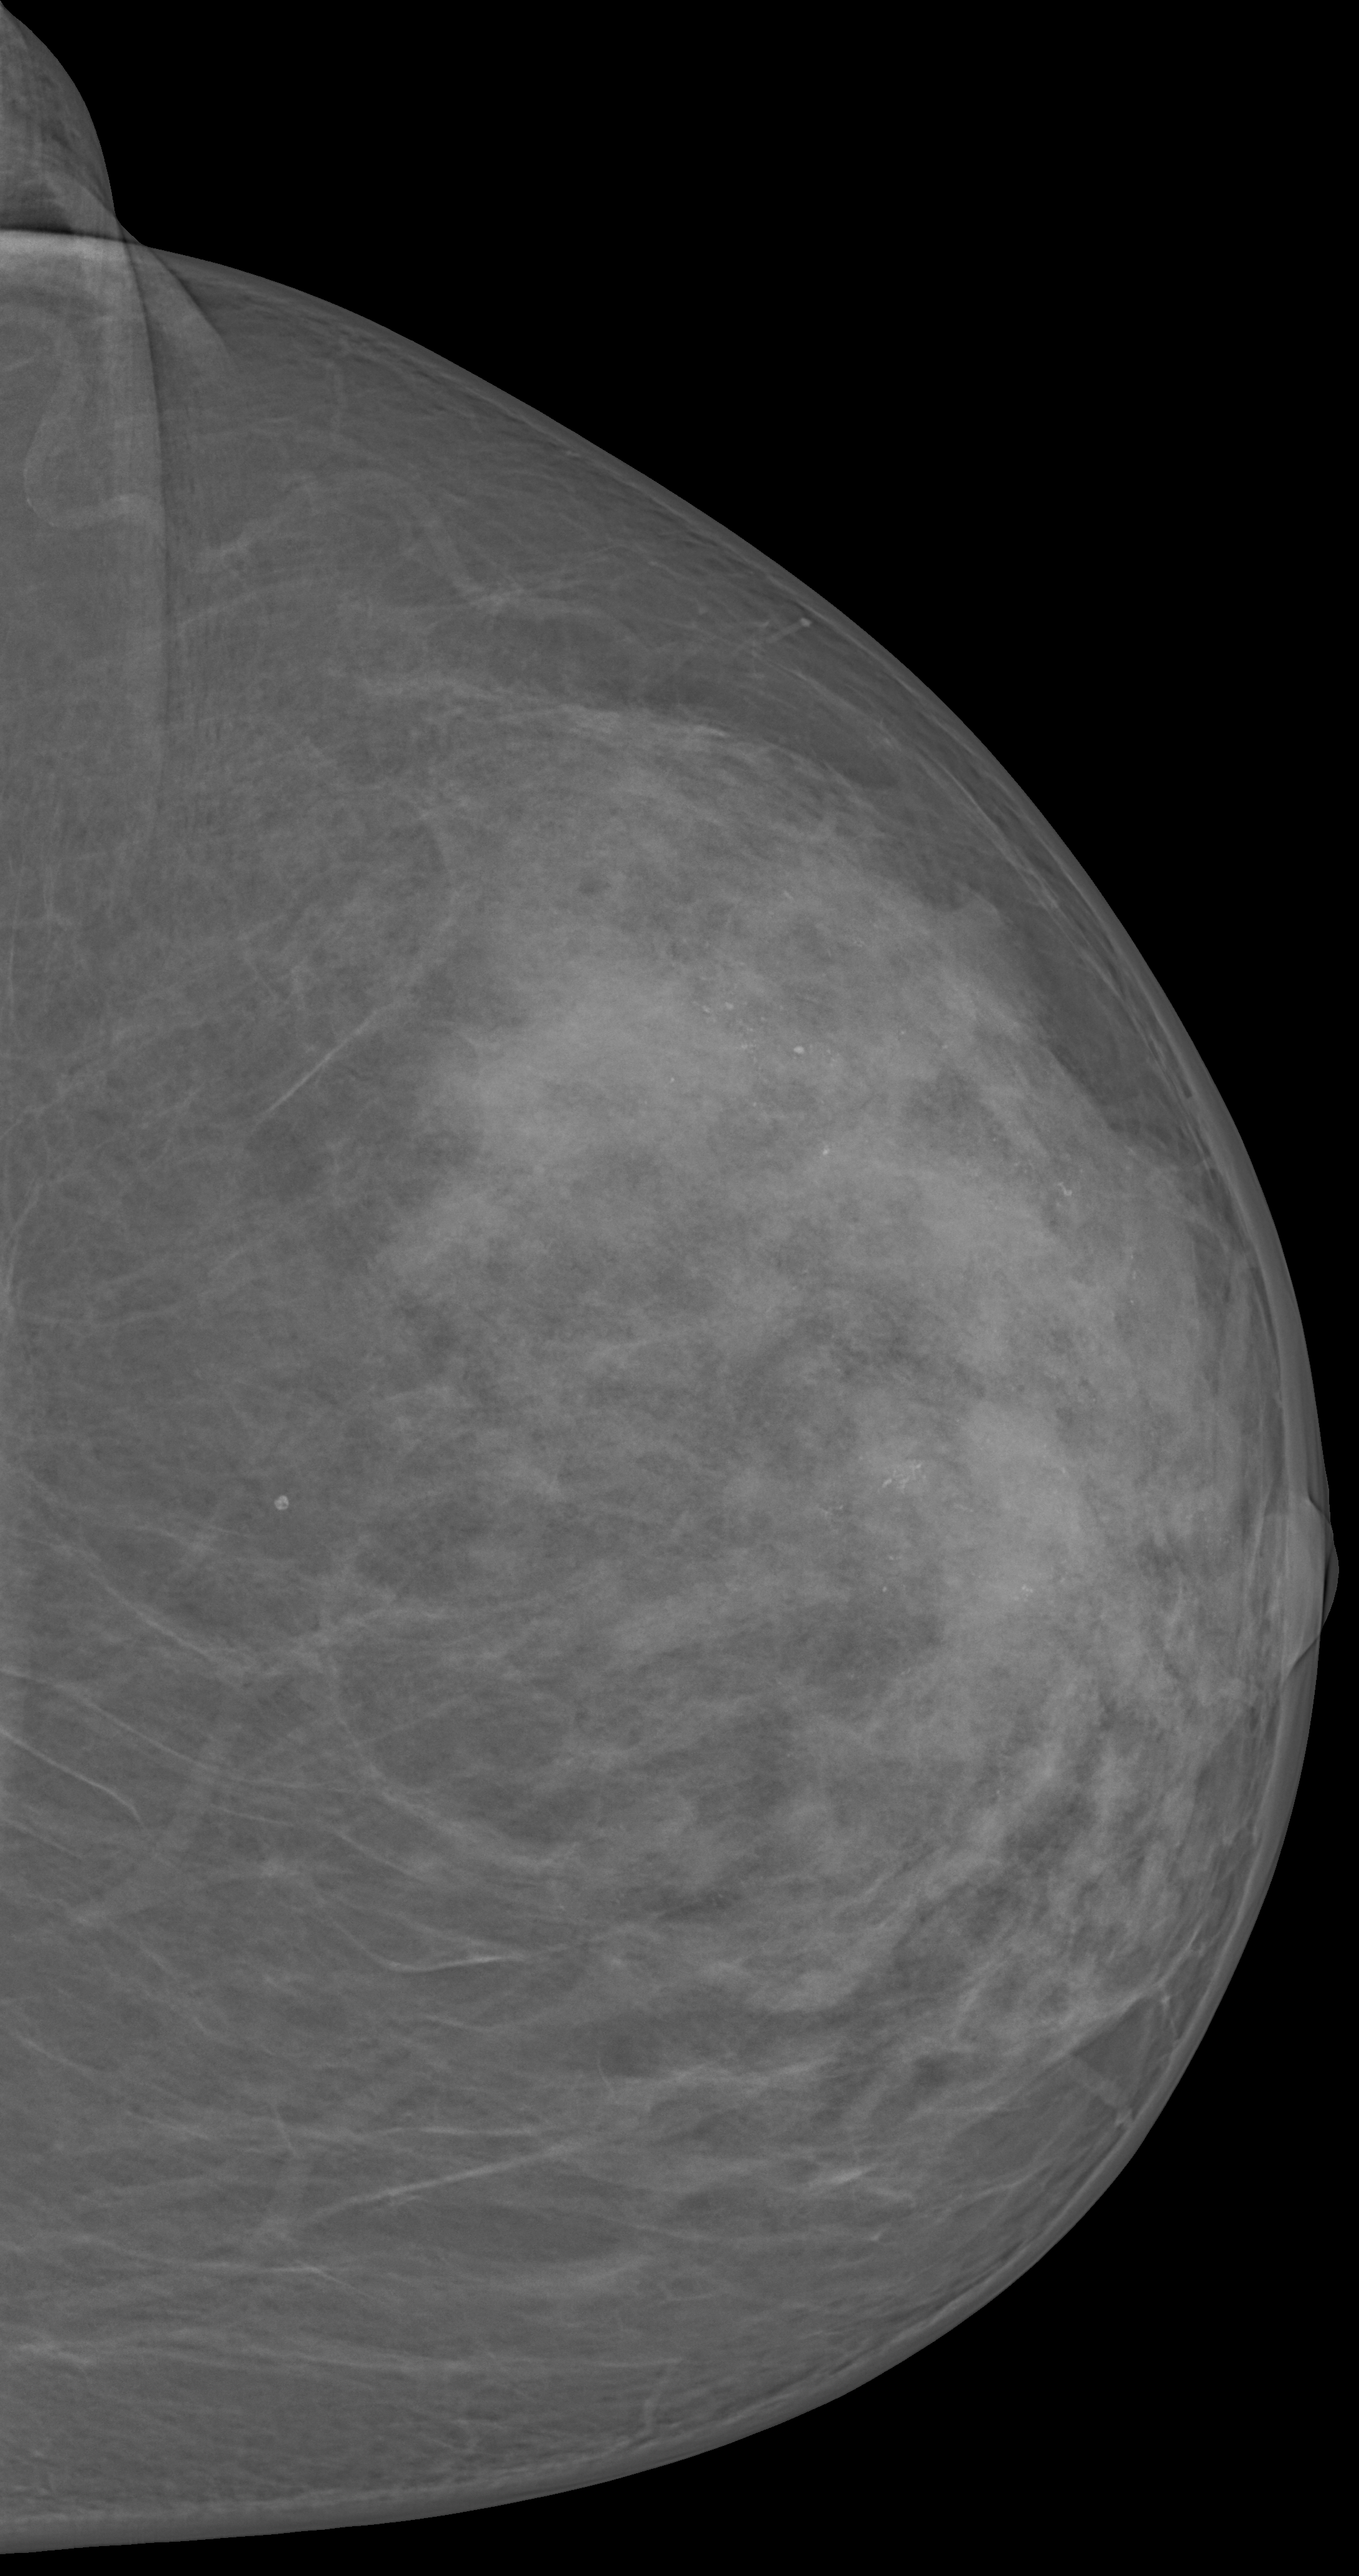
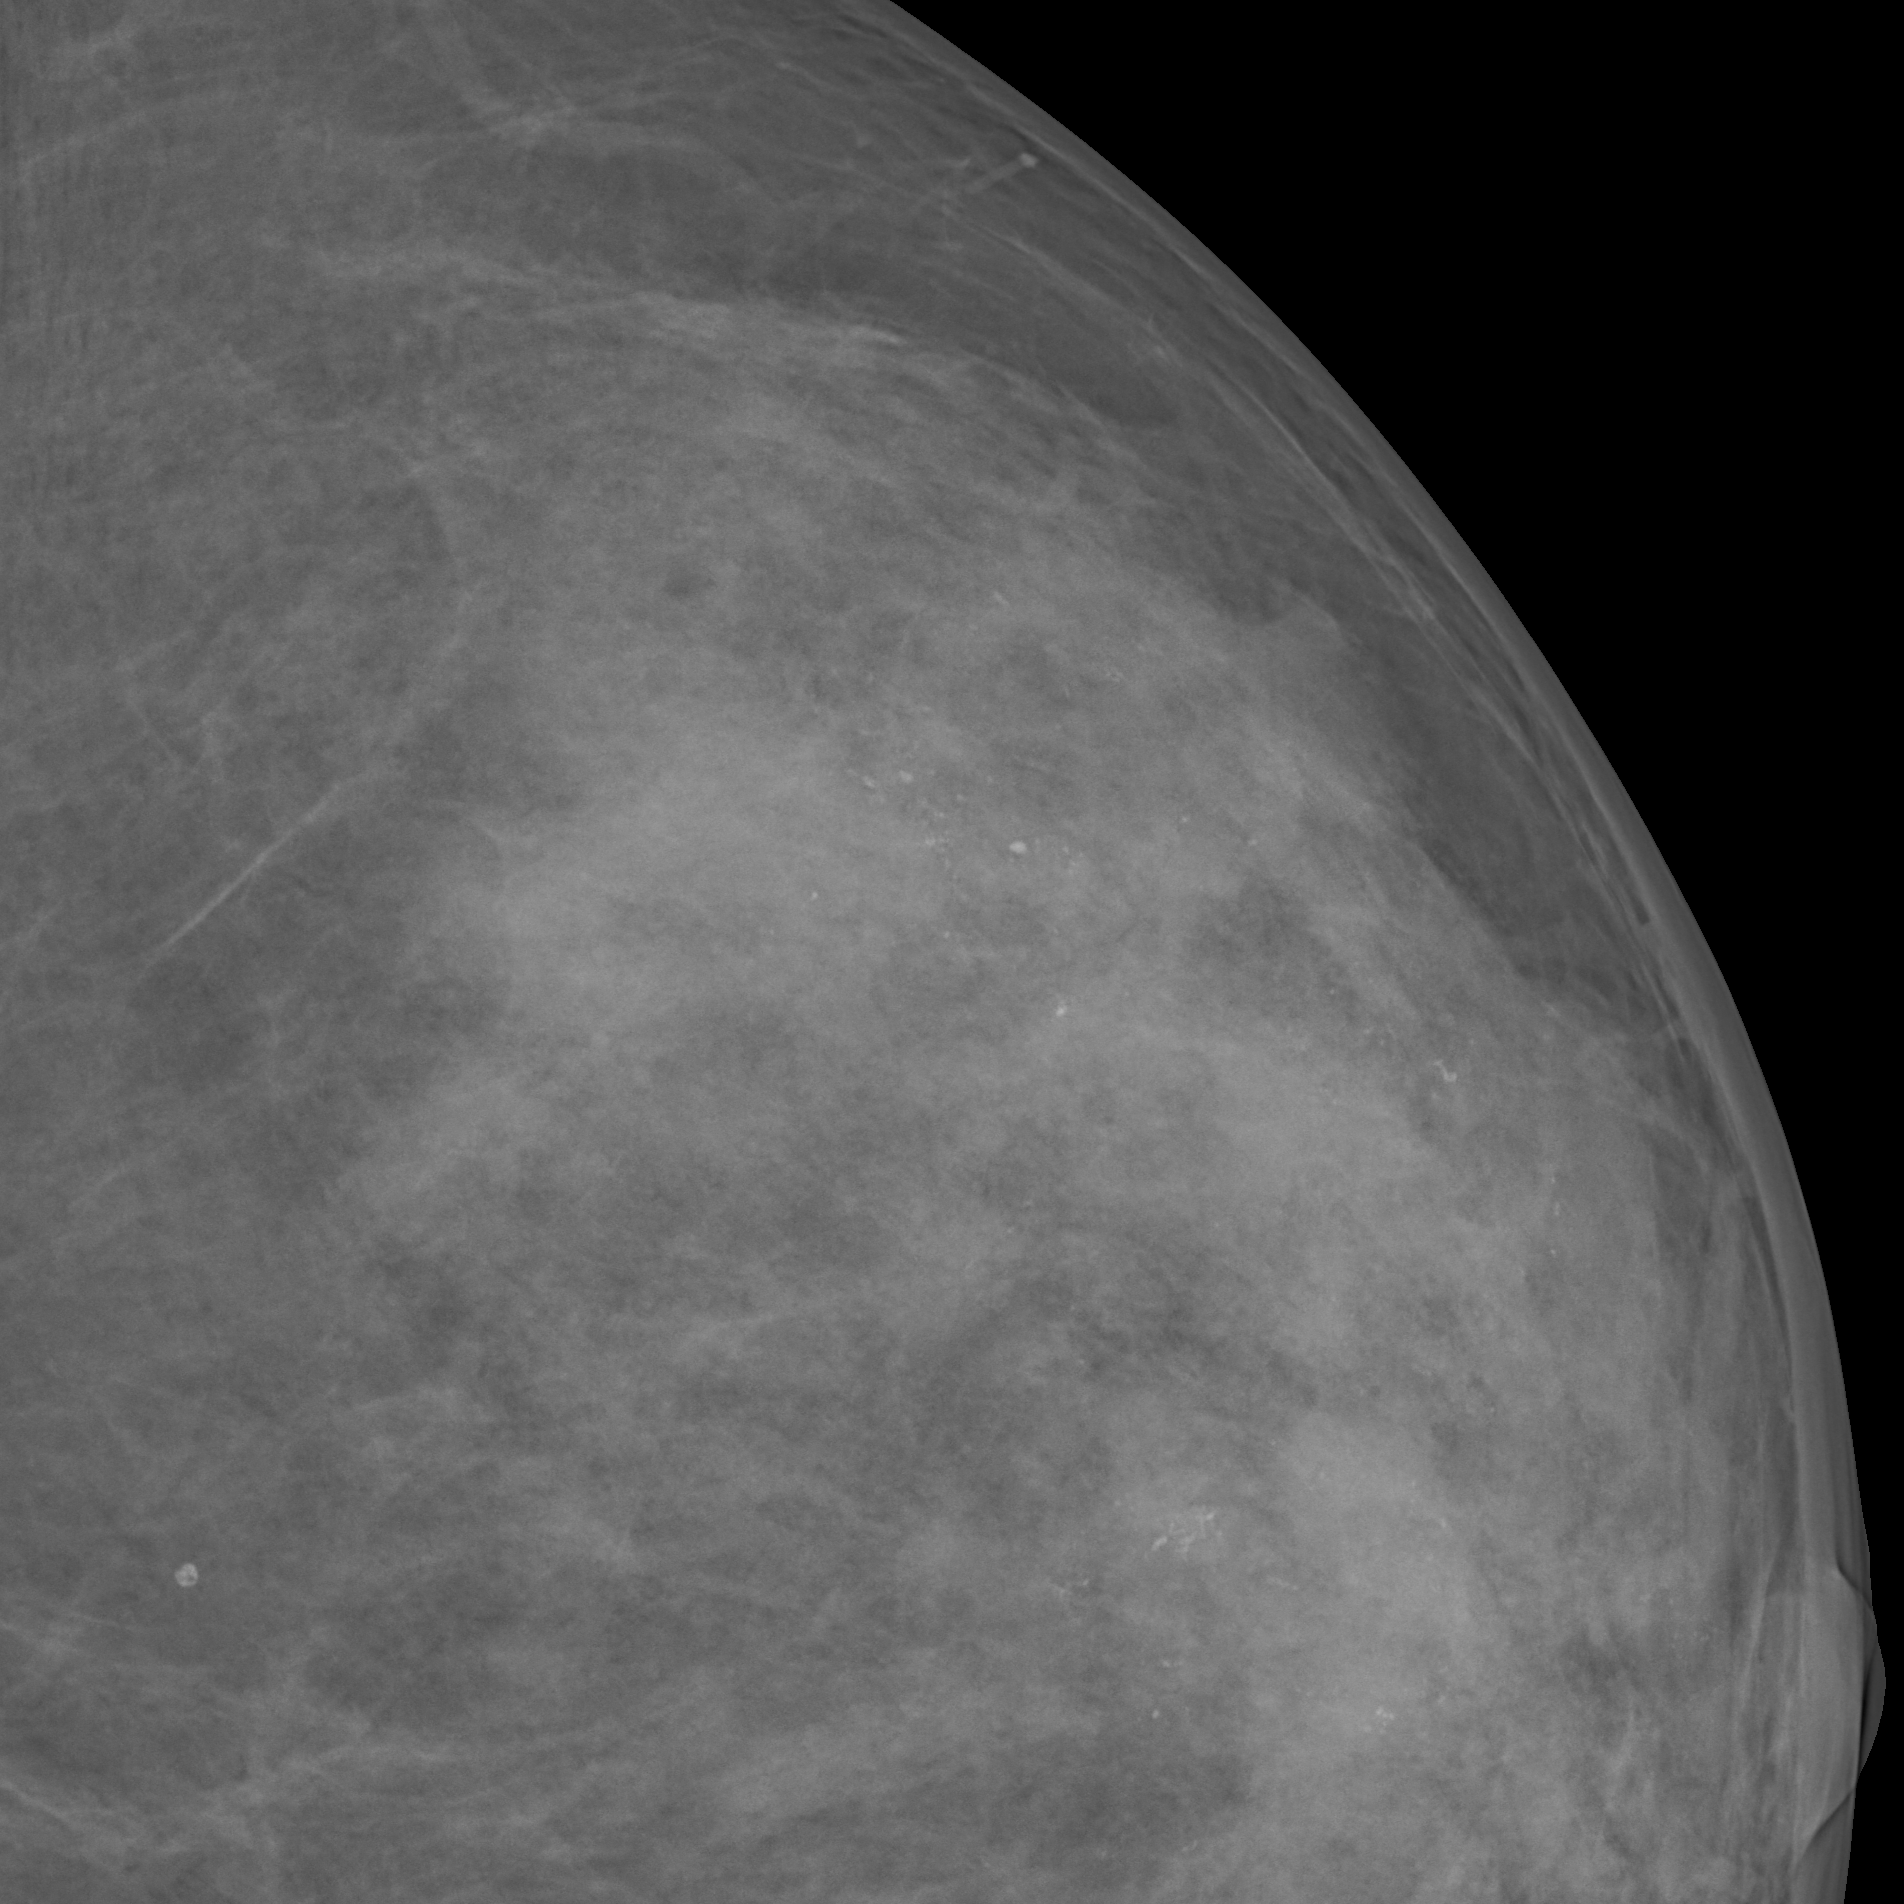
Examination: mammography. Left breast, CC view.
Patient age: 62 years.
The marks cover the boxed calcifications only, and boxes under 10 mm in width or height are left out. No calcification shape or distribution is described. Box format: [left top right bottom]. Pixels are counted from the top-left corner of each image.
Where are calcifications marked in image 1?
In image 1, one box marks microcalcifications, at [563 865 1195 1680].
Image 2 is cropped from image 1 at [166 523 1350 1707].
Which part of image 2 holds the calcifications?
The marked calcifications lie within [639 550 1654 1860] in image 2.